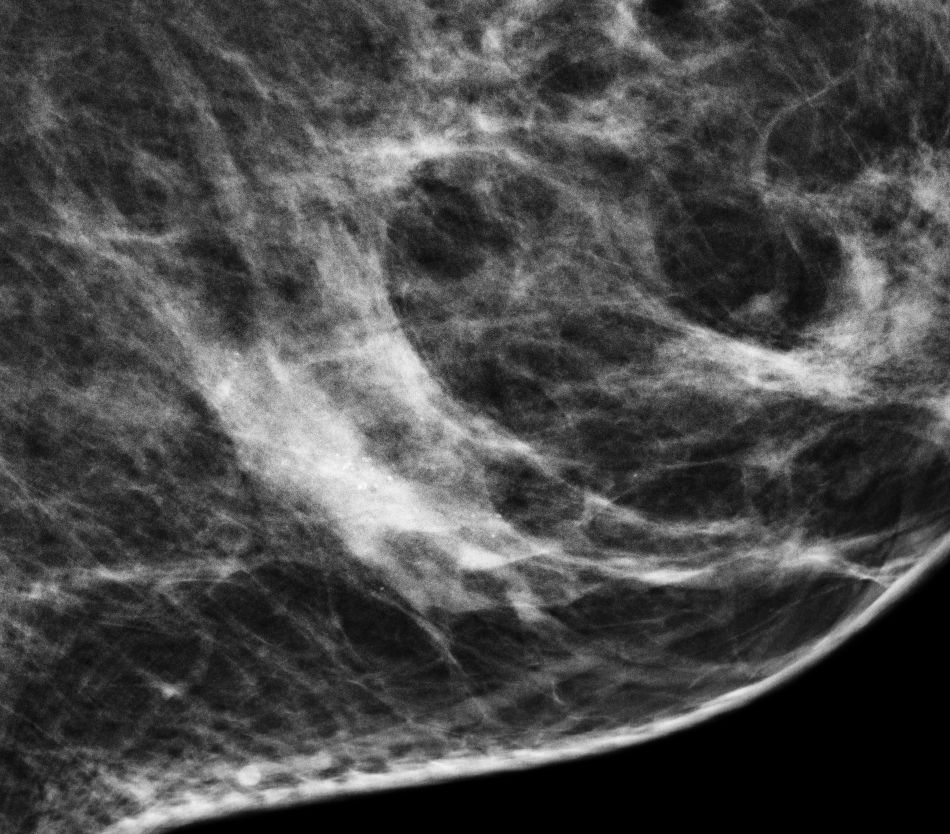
This image is cropped from a mammogram.
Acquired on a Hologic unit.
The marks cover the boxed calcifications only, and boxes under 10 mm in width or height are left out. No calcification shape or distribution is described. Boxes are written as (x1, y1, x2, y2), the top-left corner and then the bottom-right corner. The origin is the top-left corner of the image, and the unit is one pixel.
Marked calcifications: (314, 414, 558, 593)